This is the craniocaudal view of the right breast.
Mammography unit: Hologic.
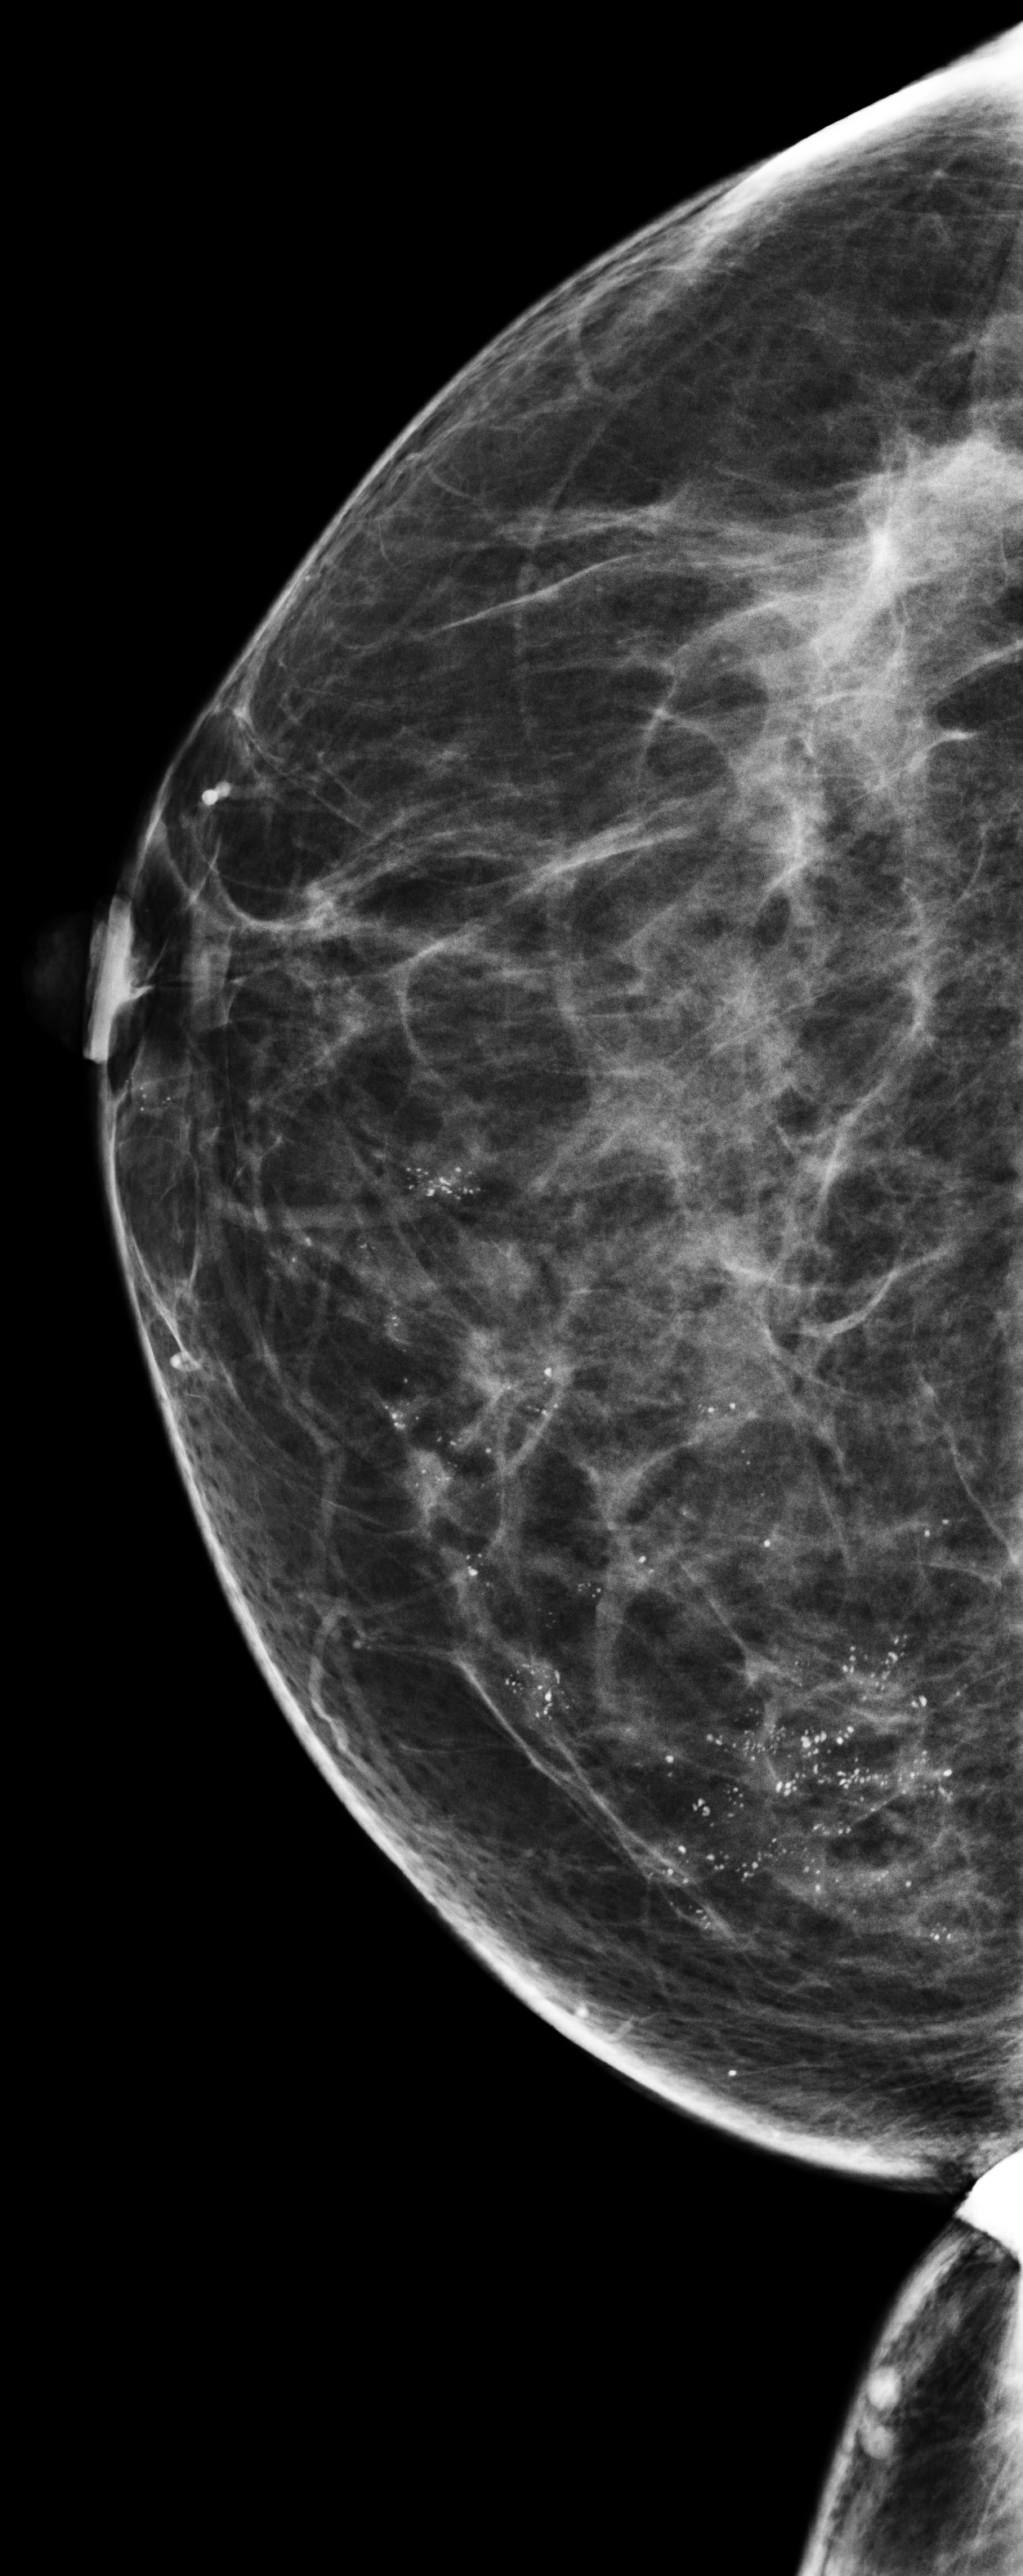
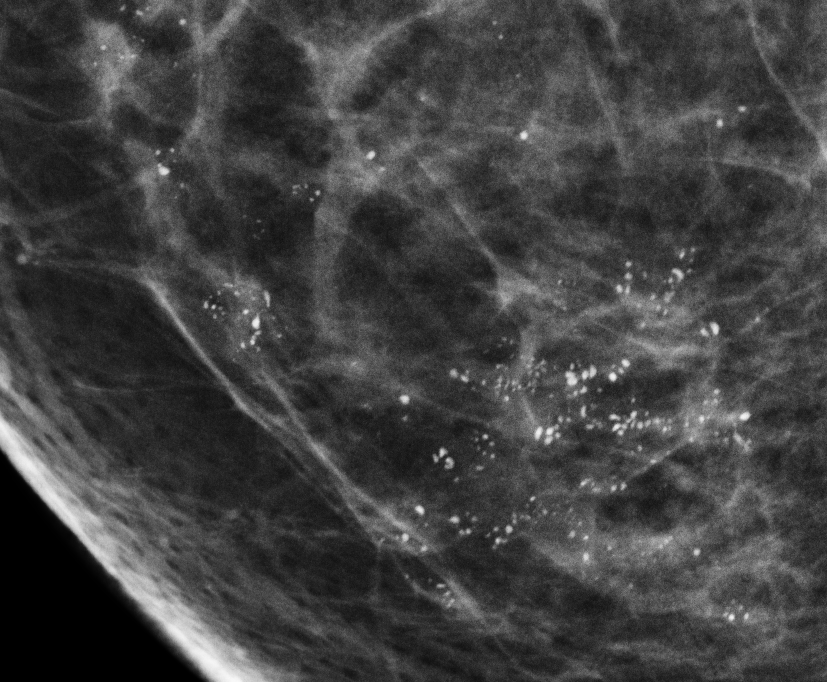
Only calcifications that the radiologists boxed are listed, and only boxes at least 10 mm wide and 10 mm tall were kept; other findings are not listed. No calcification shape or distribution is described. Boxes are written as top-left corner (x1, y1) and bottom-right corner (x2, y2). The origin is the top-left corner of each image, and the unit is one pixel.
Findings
In image 1, one box marks microcalcifications, at {"x1": 660, "y1": 1615, "x2": 975, "y2": 1957}.
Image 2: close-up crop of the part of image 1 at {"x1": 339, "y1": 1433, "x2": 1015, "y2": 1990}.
The radiologists marked microcalcifications in image 2: {"x1": 393, "y1": 223, "x2": 778, "y2": 642}.